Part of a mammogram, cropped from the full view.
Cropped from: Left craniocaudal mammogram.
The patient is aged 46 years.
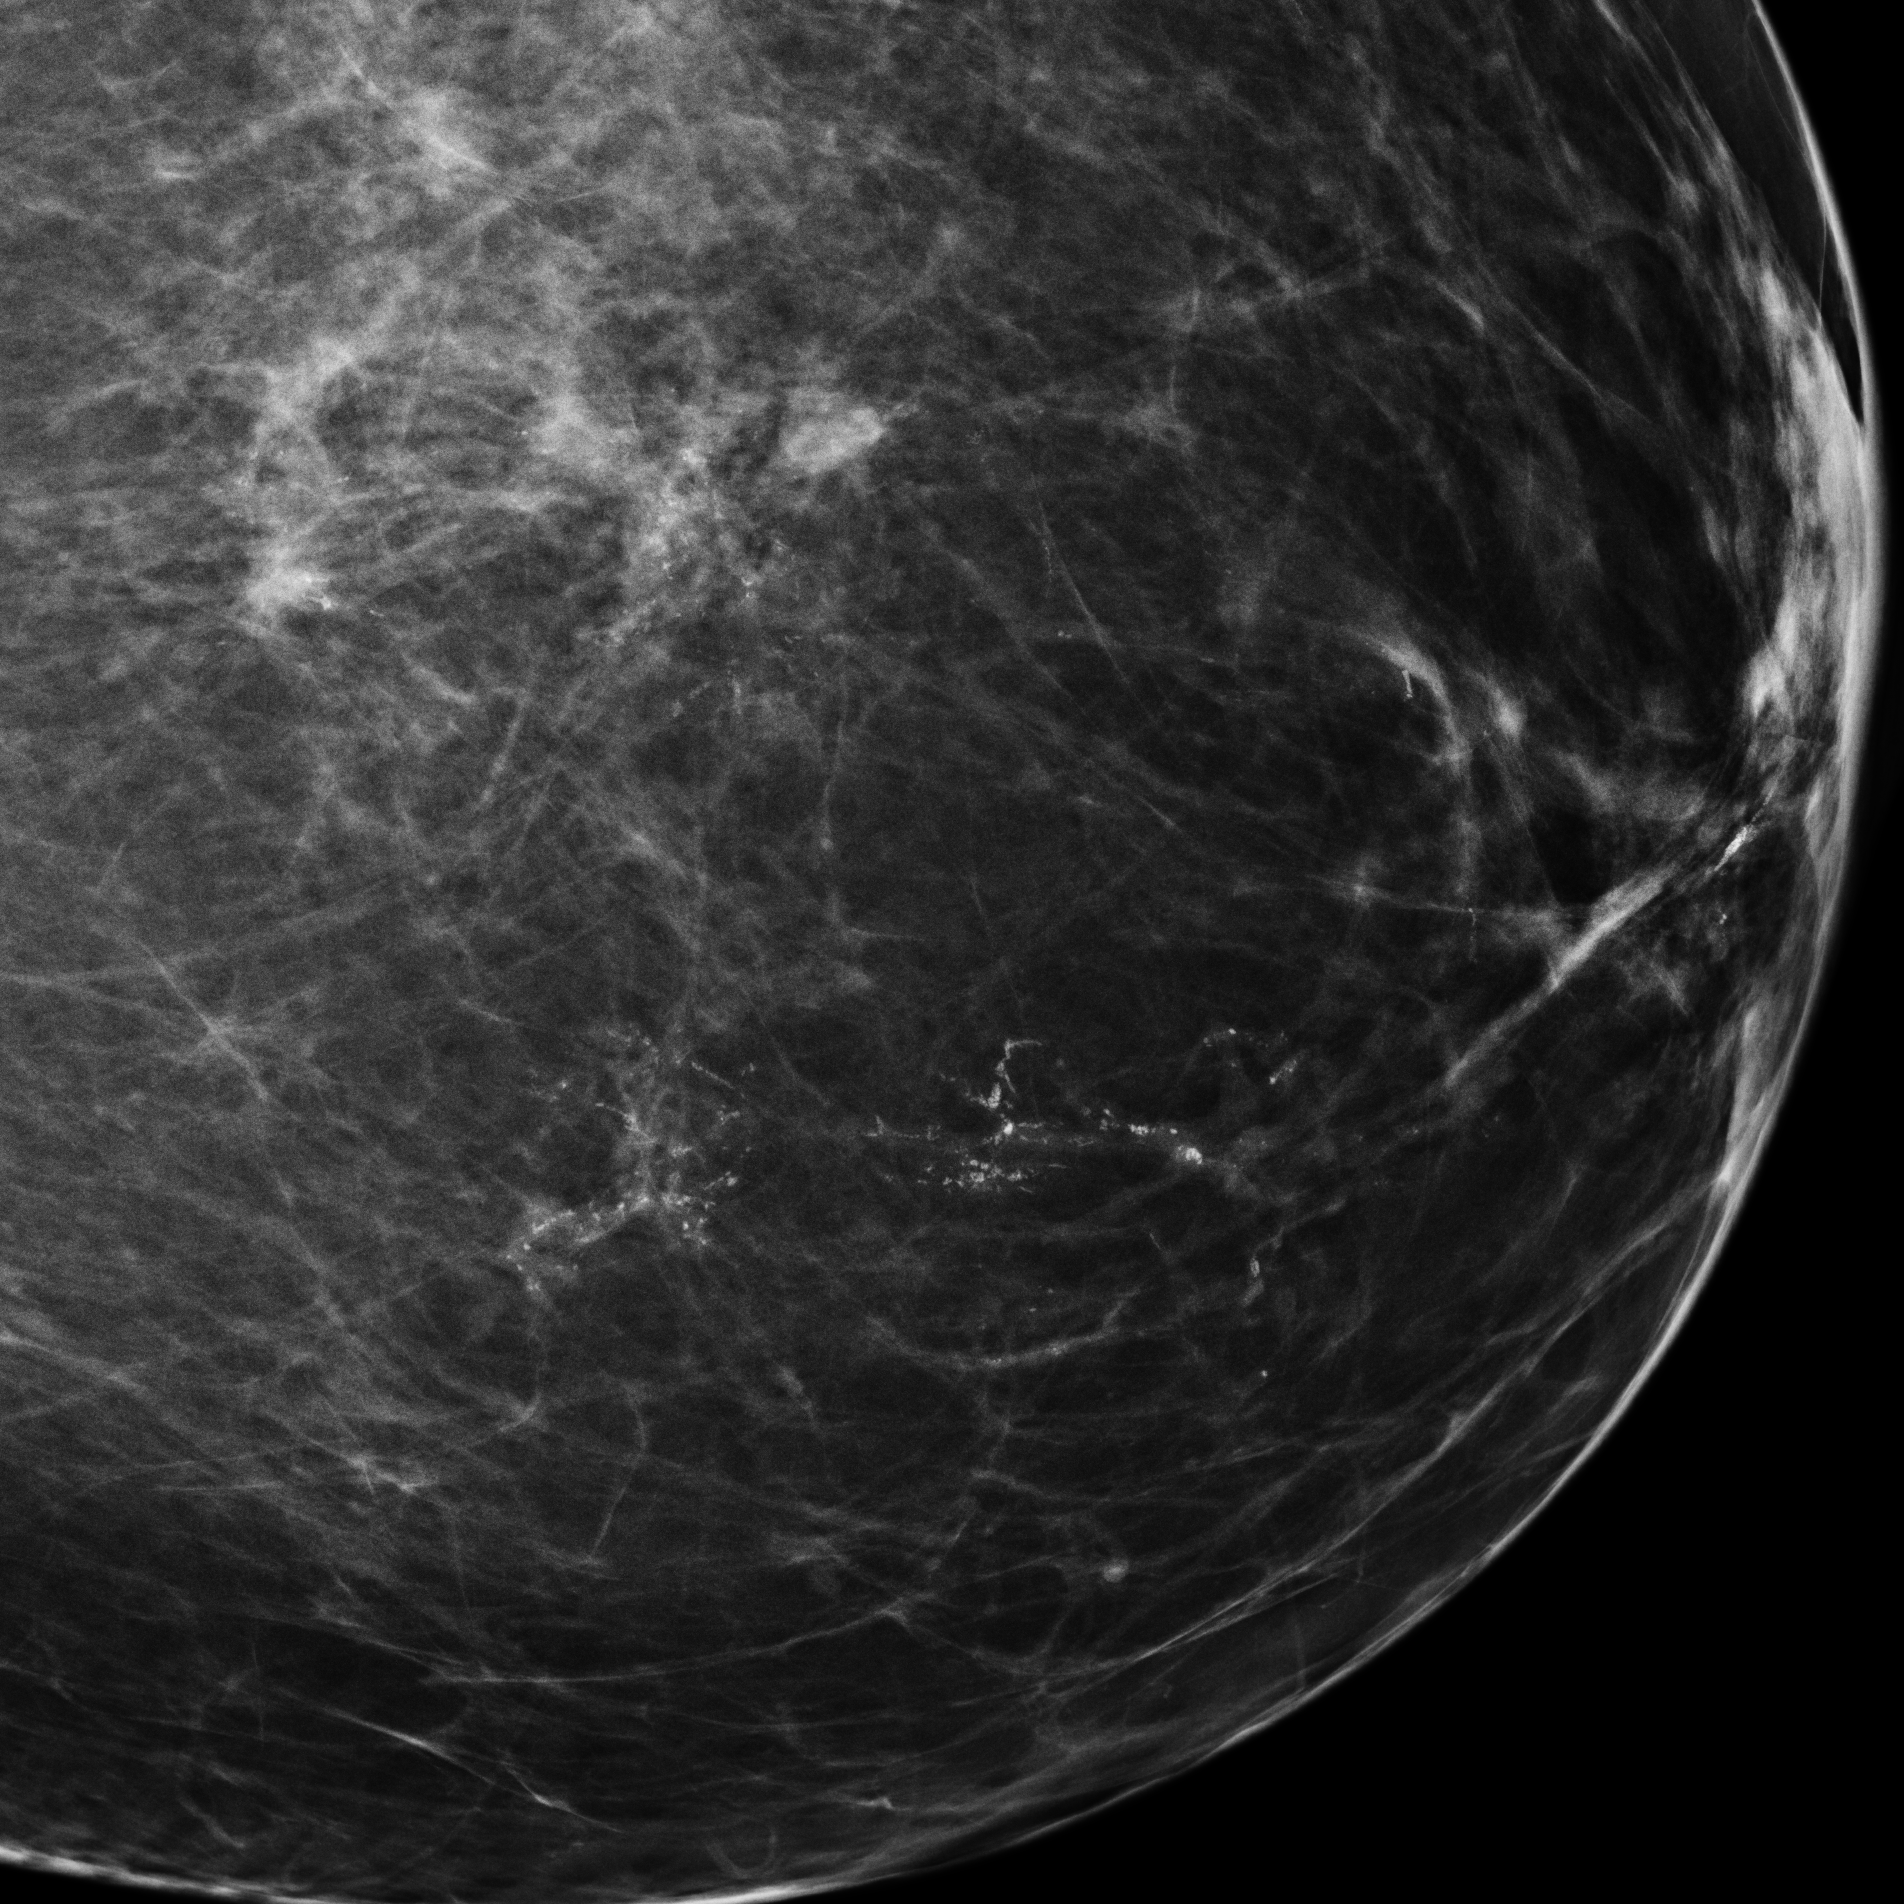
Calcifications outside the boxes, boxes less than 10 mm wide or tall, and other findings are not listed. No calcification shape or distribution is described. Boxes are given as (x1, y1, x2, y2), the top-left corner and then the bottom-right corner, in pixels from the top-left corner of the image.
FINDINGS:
The radiologists marked microcalcifications: (289, 231, 913, 650) and (479, 970, 1547, 1318).